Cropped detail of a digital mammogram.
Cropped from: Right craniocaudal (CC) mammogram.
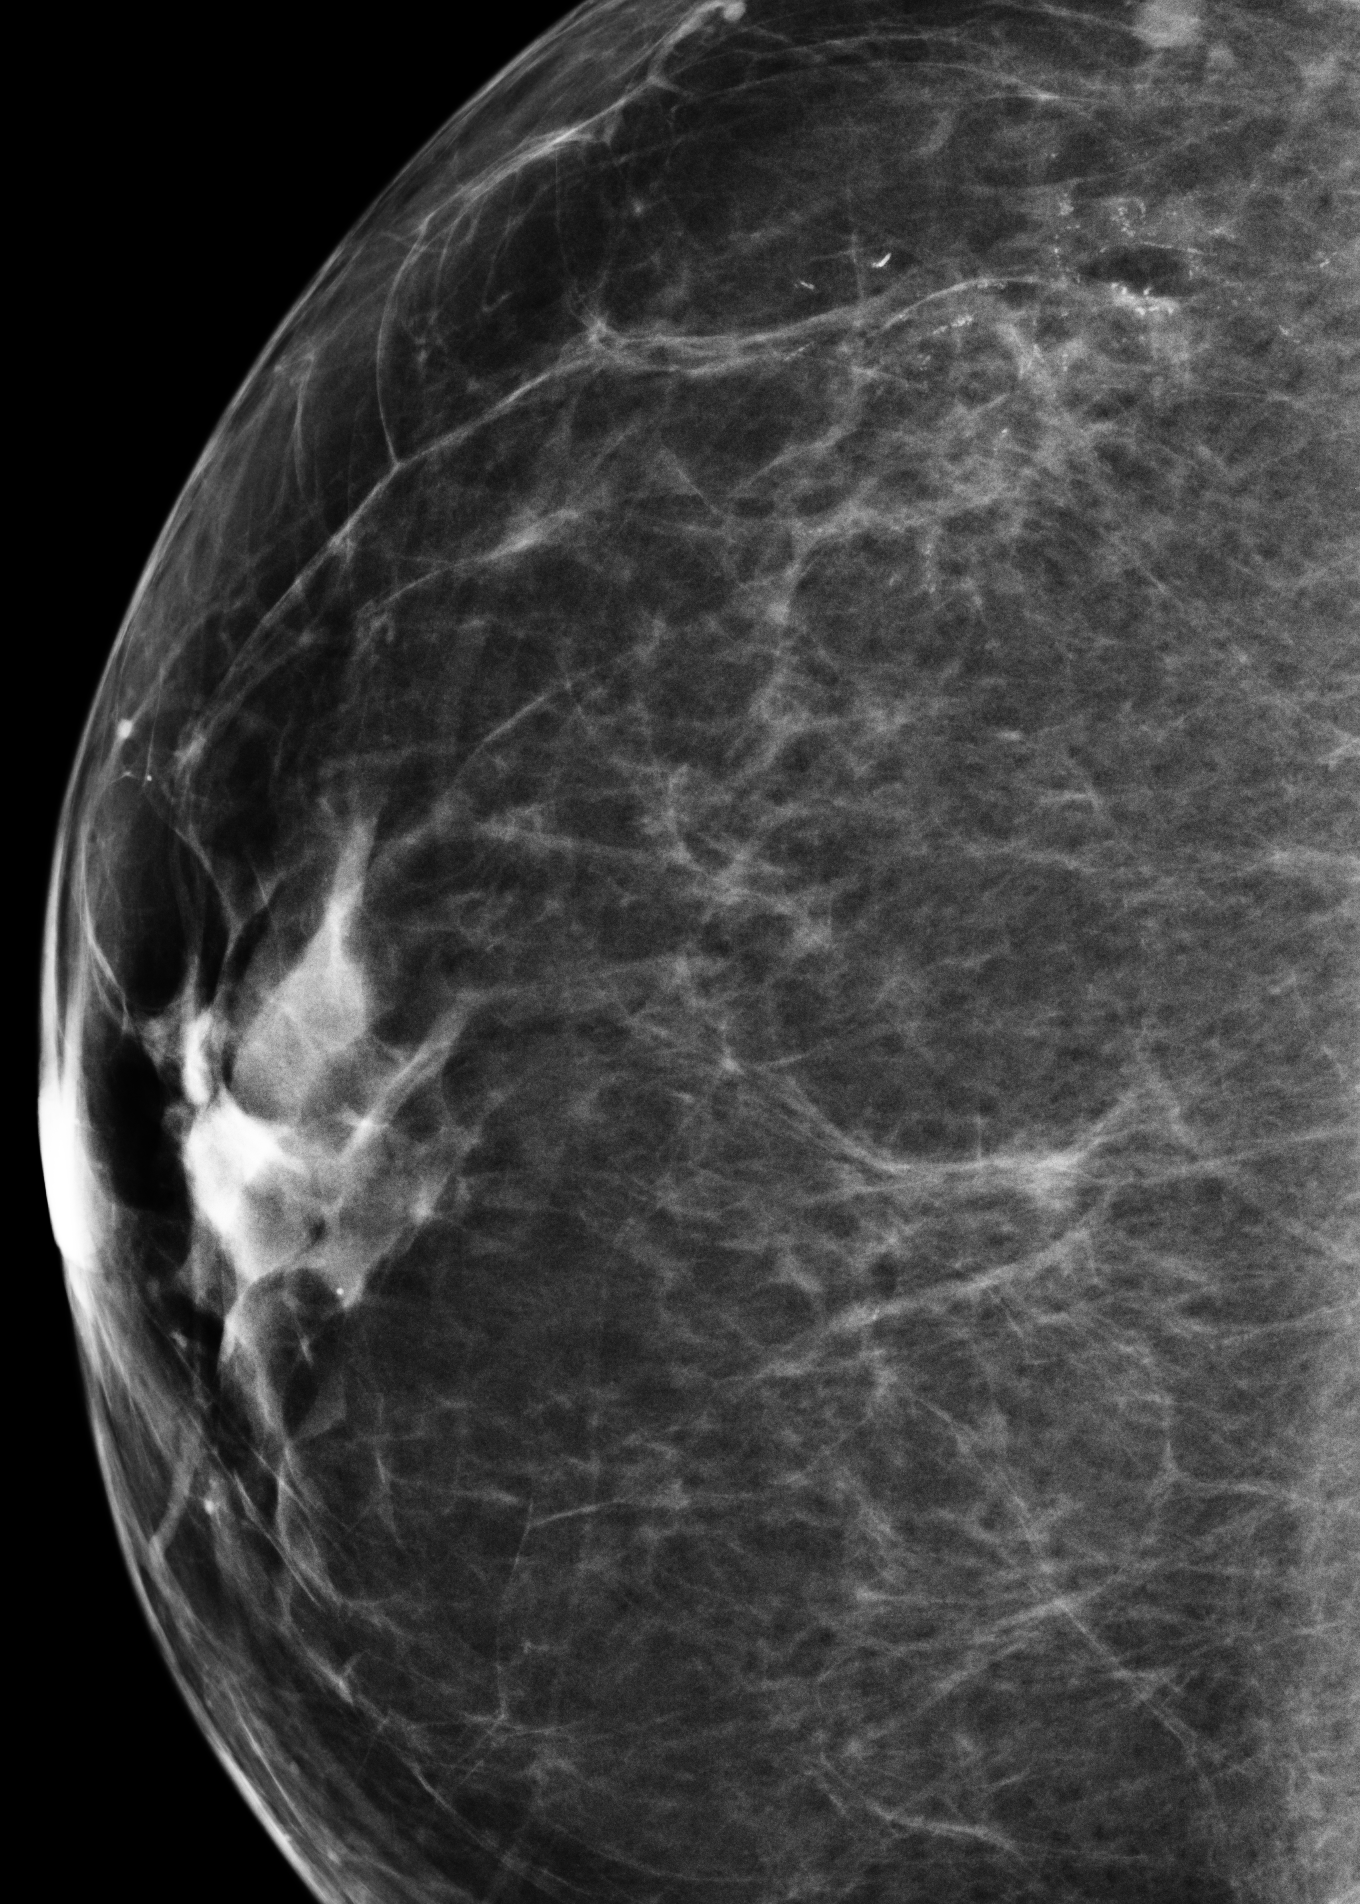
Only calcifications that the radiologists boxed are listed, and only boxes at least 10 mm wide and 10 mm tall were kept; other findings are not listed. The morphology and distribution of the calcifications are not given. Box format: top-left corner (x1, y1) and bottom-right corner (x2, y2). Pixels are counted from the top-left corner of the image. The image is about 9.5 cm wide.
Marked microcalcifications: (x1=765, y1=160, x2=1360, y2=492)
Box size (width x height): about 42 x 23 mm